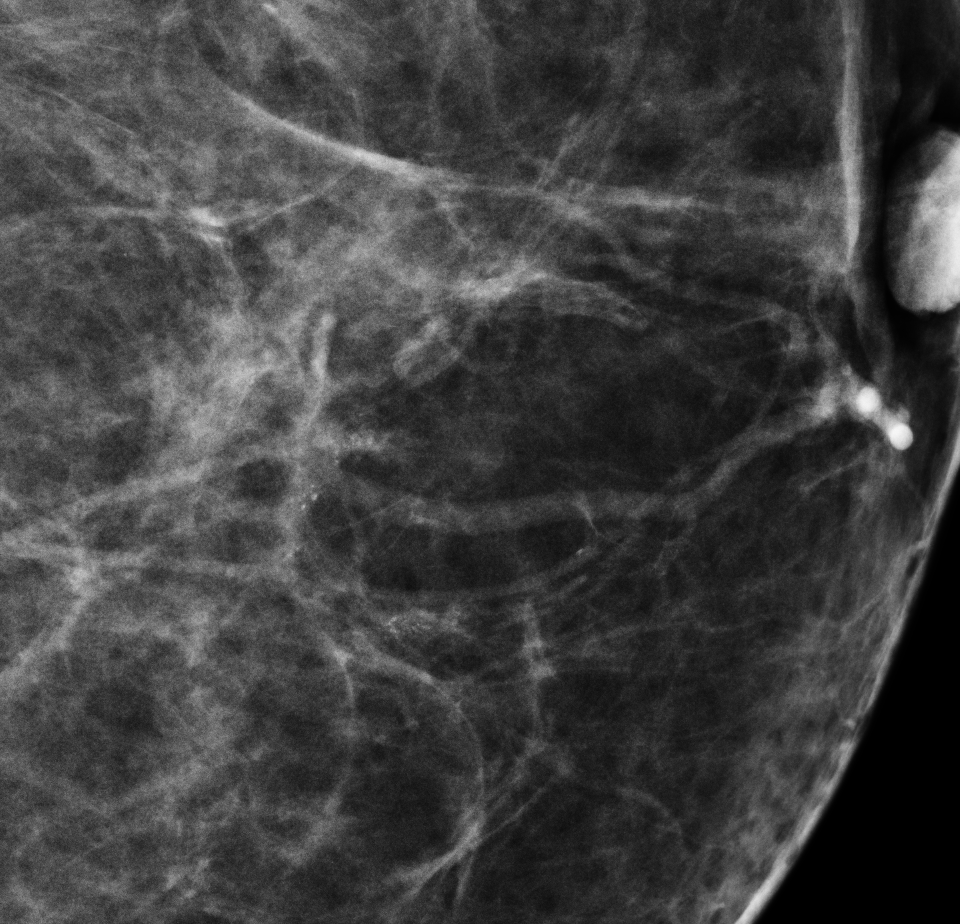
Part of a mammogram, cropped from the full view.
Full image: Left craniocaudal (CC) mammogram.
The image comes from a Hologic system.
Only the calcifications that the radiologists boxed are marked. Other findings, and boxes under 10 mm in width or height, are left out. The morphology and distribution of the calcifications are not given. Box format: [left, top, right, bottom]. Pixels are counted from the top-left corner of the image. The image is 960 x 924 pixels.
{"finding": "microcalcifications", "boxes": [[270, 438, 485, 650]]}